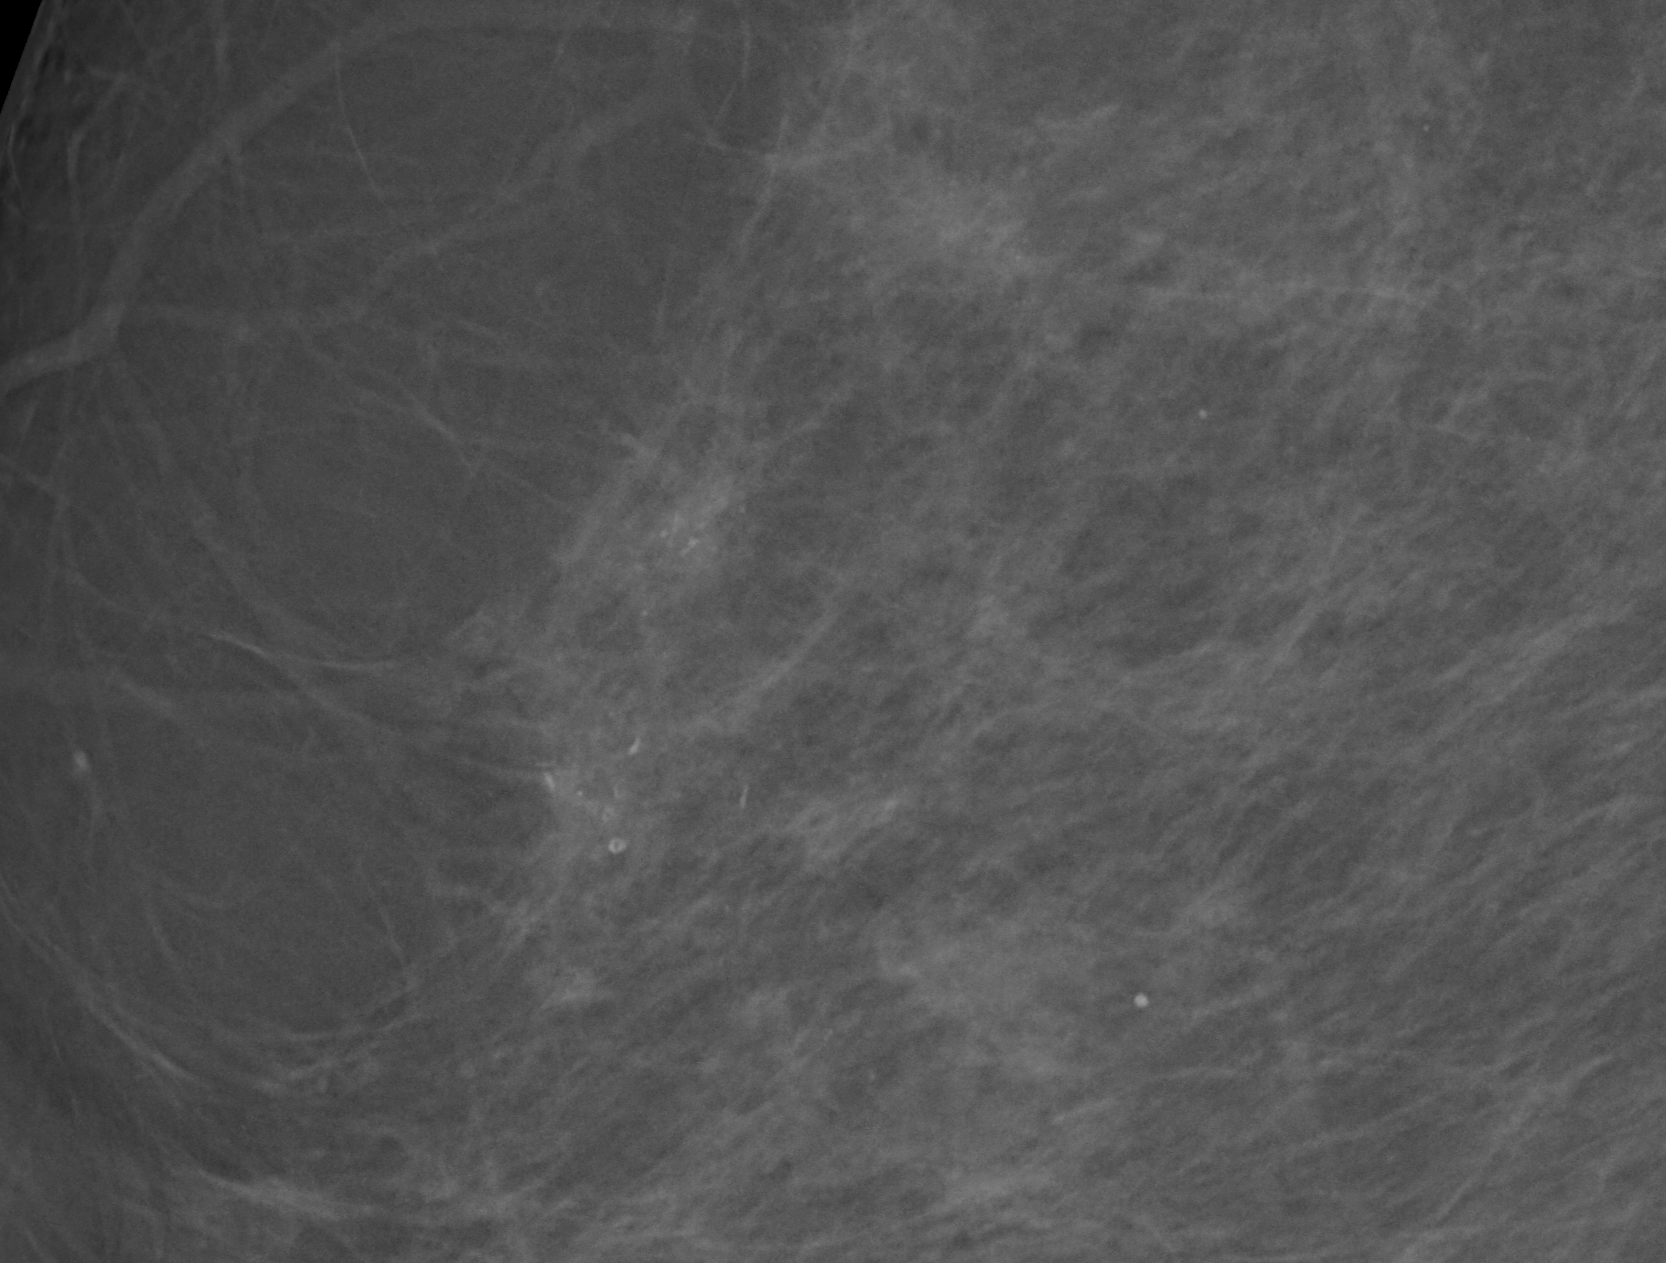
Cropped detail of a digital mammogram.
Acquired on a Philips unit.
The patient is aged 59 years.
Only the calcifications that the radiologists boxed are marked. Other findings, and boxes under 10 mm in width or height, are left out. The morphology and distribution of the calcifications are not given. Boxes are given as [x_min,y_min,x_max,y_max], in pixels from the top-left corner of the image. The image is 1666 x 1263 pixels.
{"finding": "microcalcifications", "boxes": [[519,493,725,886]]}